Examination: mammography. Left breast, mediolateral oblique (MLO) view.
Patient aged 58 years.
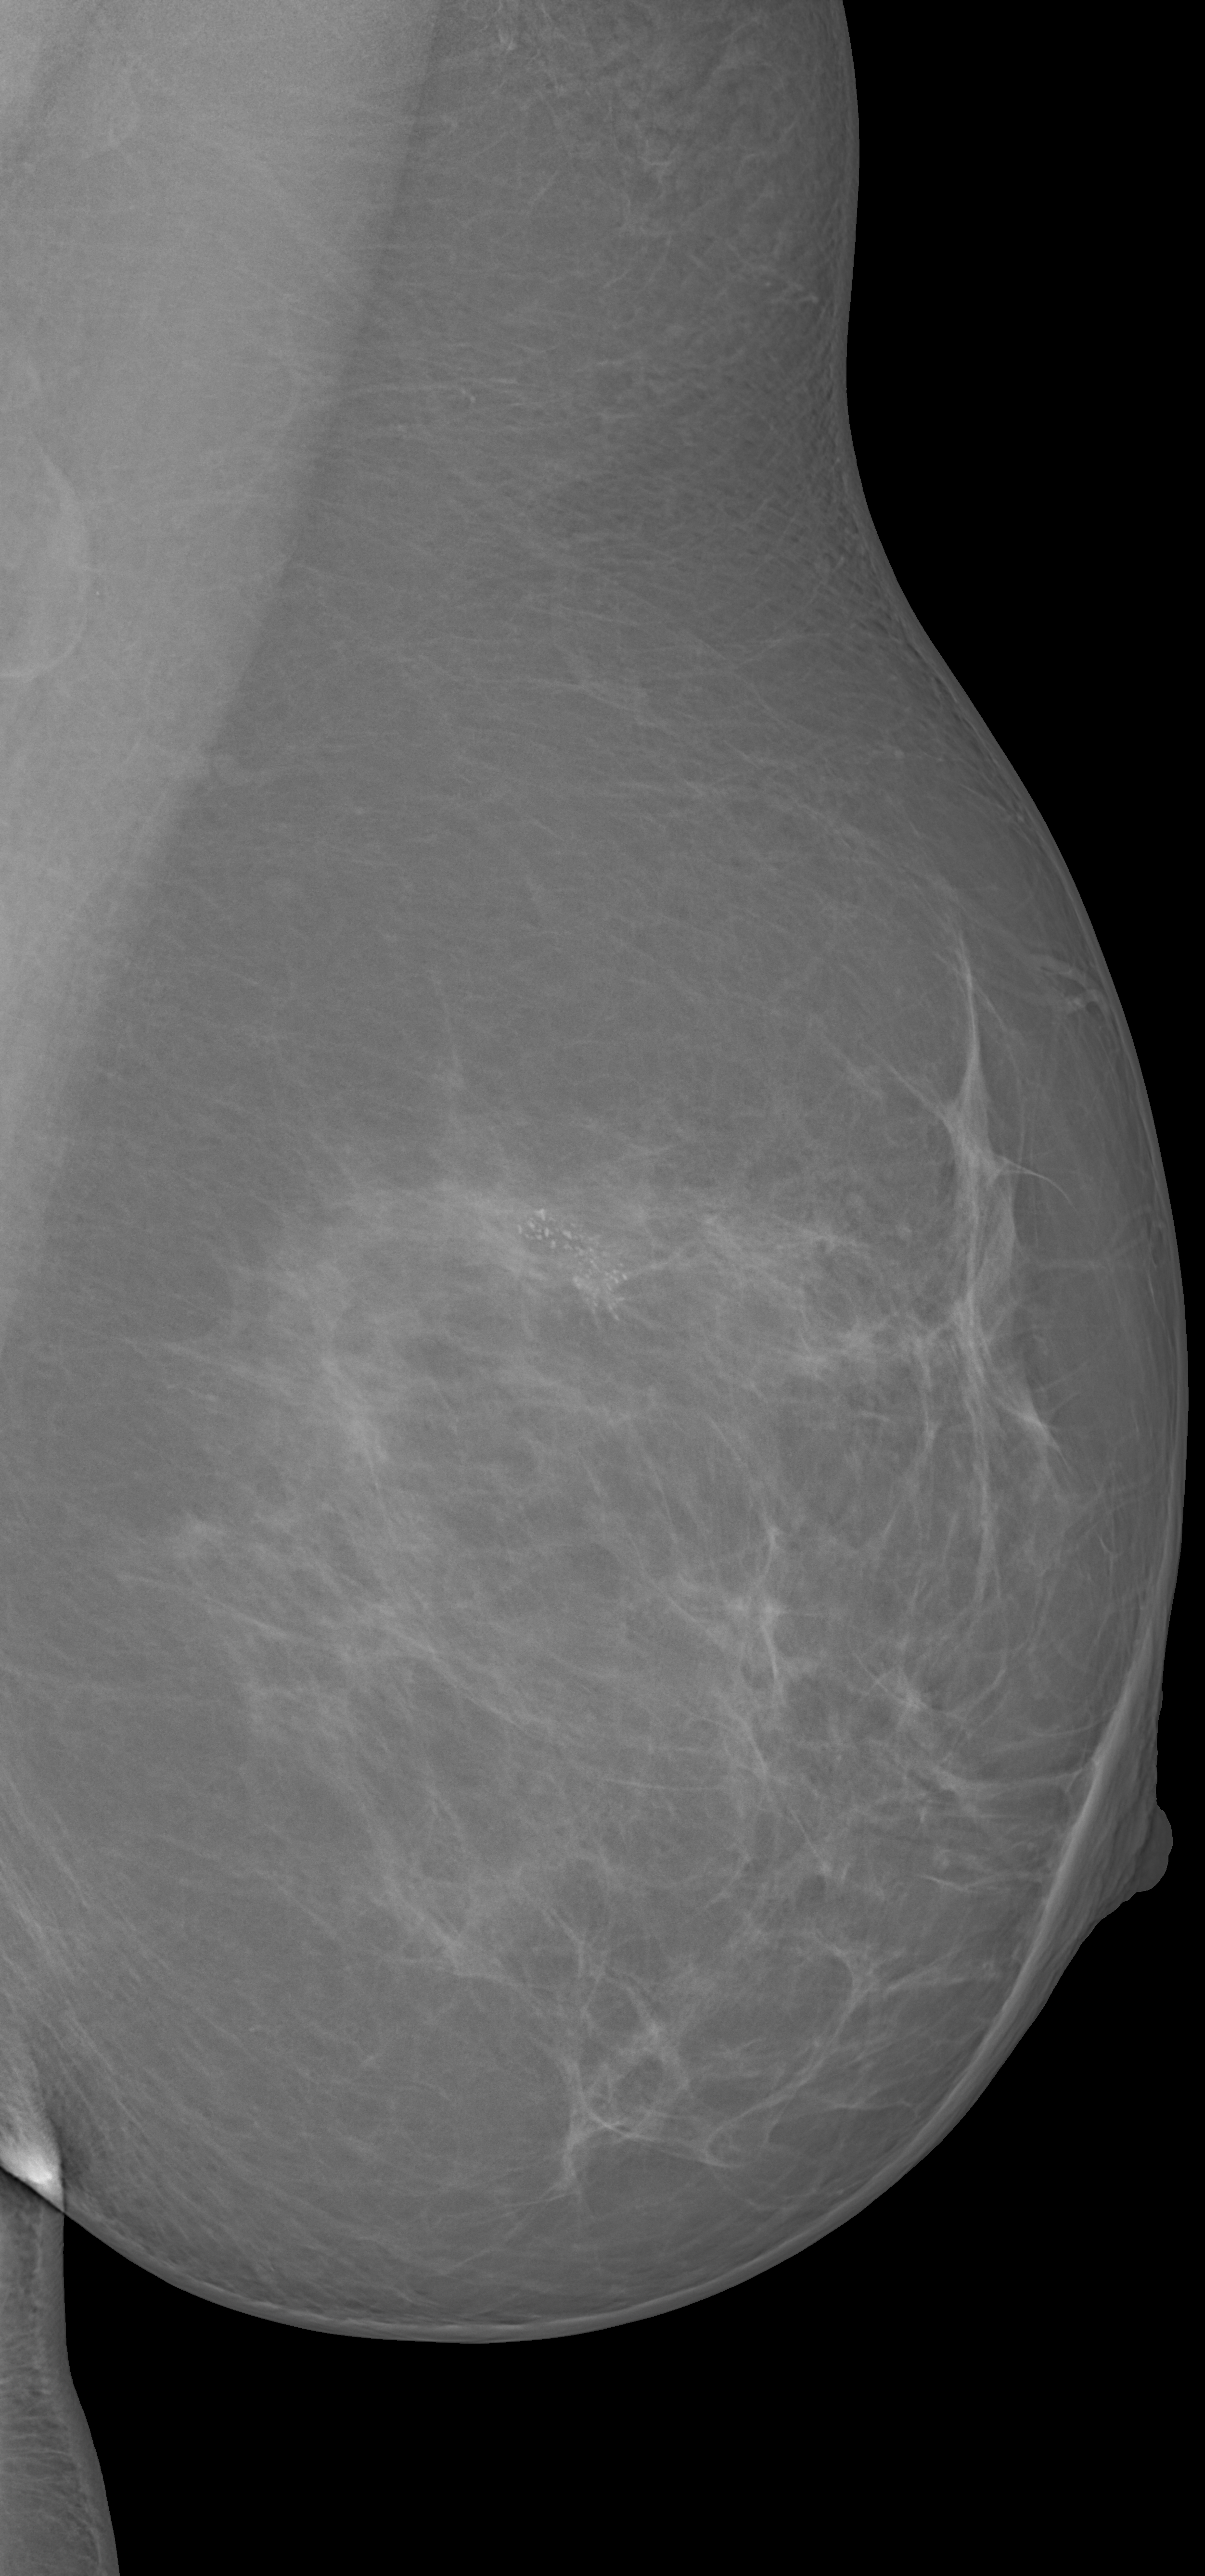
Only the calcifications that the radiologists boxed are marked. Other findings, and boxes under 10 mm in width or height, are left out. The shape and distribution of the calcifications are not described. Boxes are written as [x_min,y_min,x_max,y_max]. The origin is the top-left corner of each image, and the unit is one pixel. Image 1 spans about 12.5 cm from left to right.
Marked microcalcifications in image 1: [471,1191,635,1330]
Box size (width x height): about 17 x 14 mm
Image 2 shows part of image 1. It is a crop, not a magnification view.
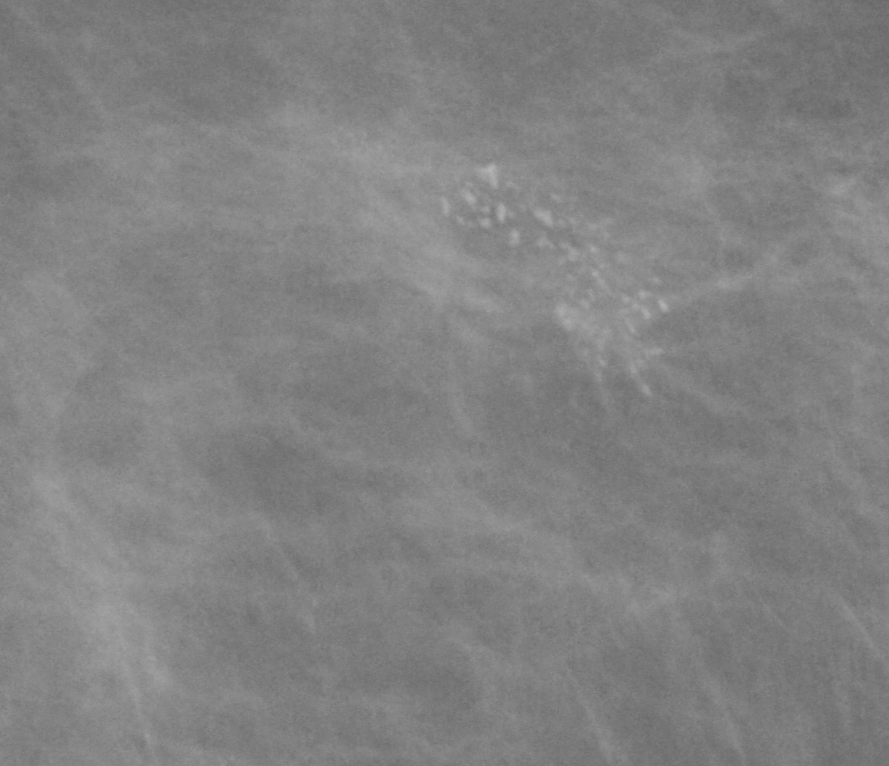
Marked microcalcifications in image 2: [344,126,685,416]